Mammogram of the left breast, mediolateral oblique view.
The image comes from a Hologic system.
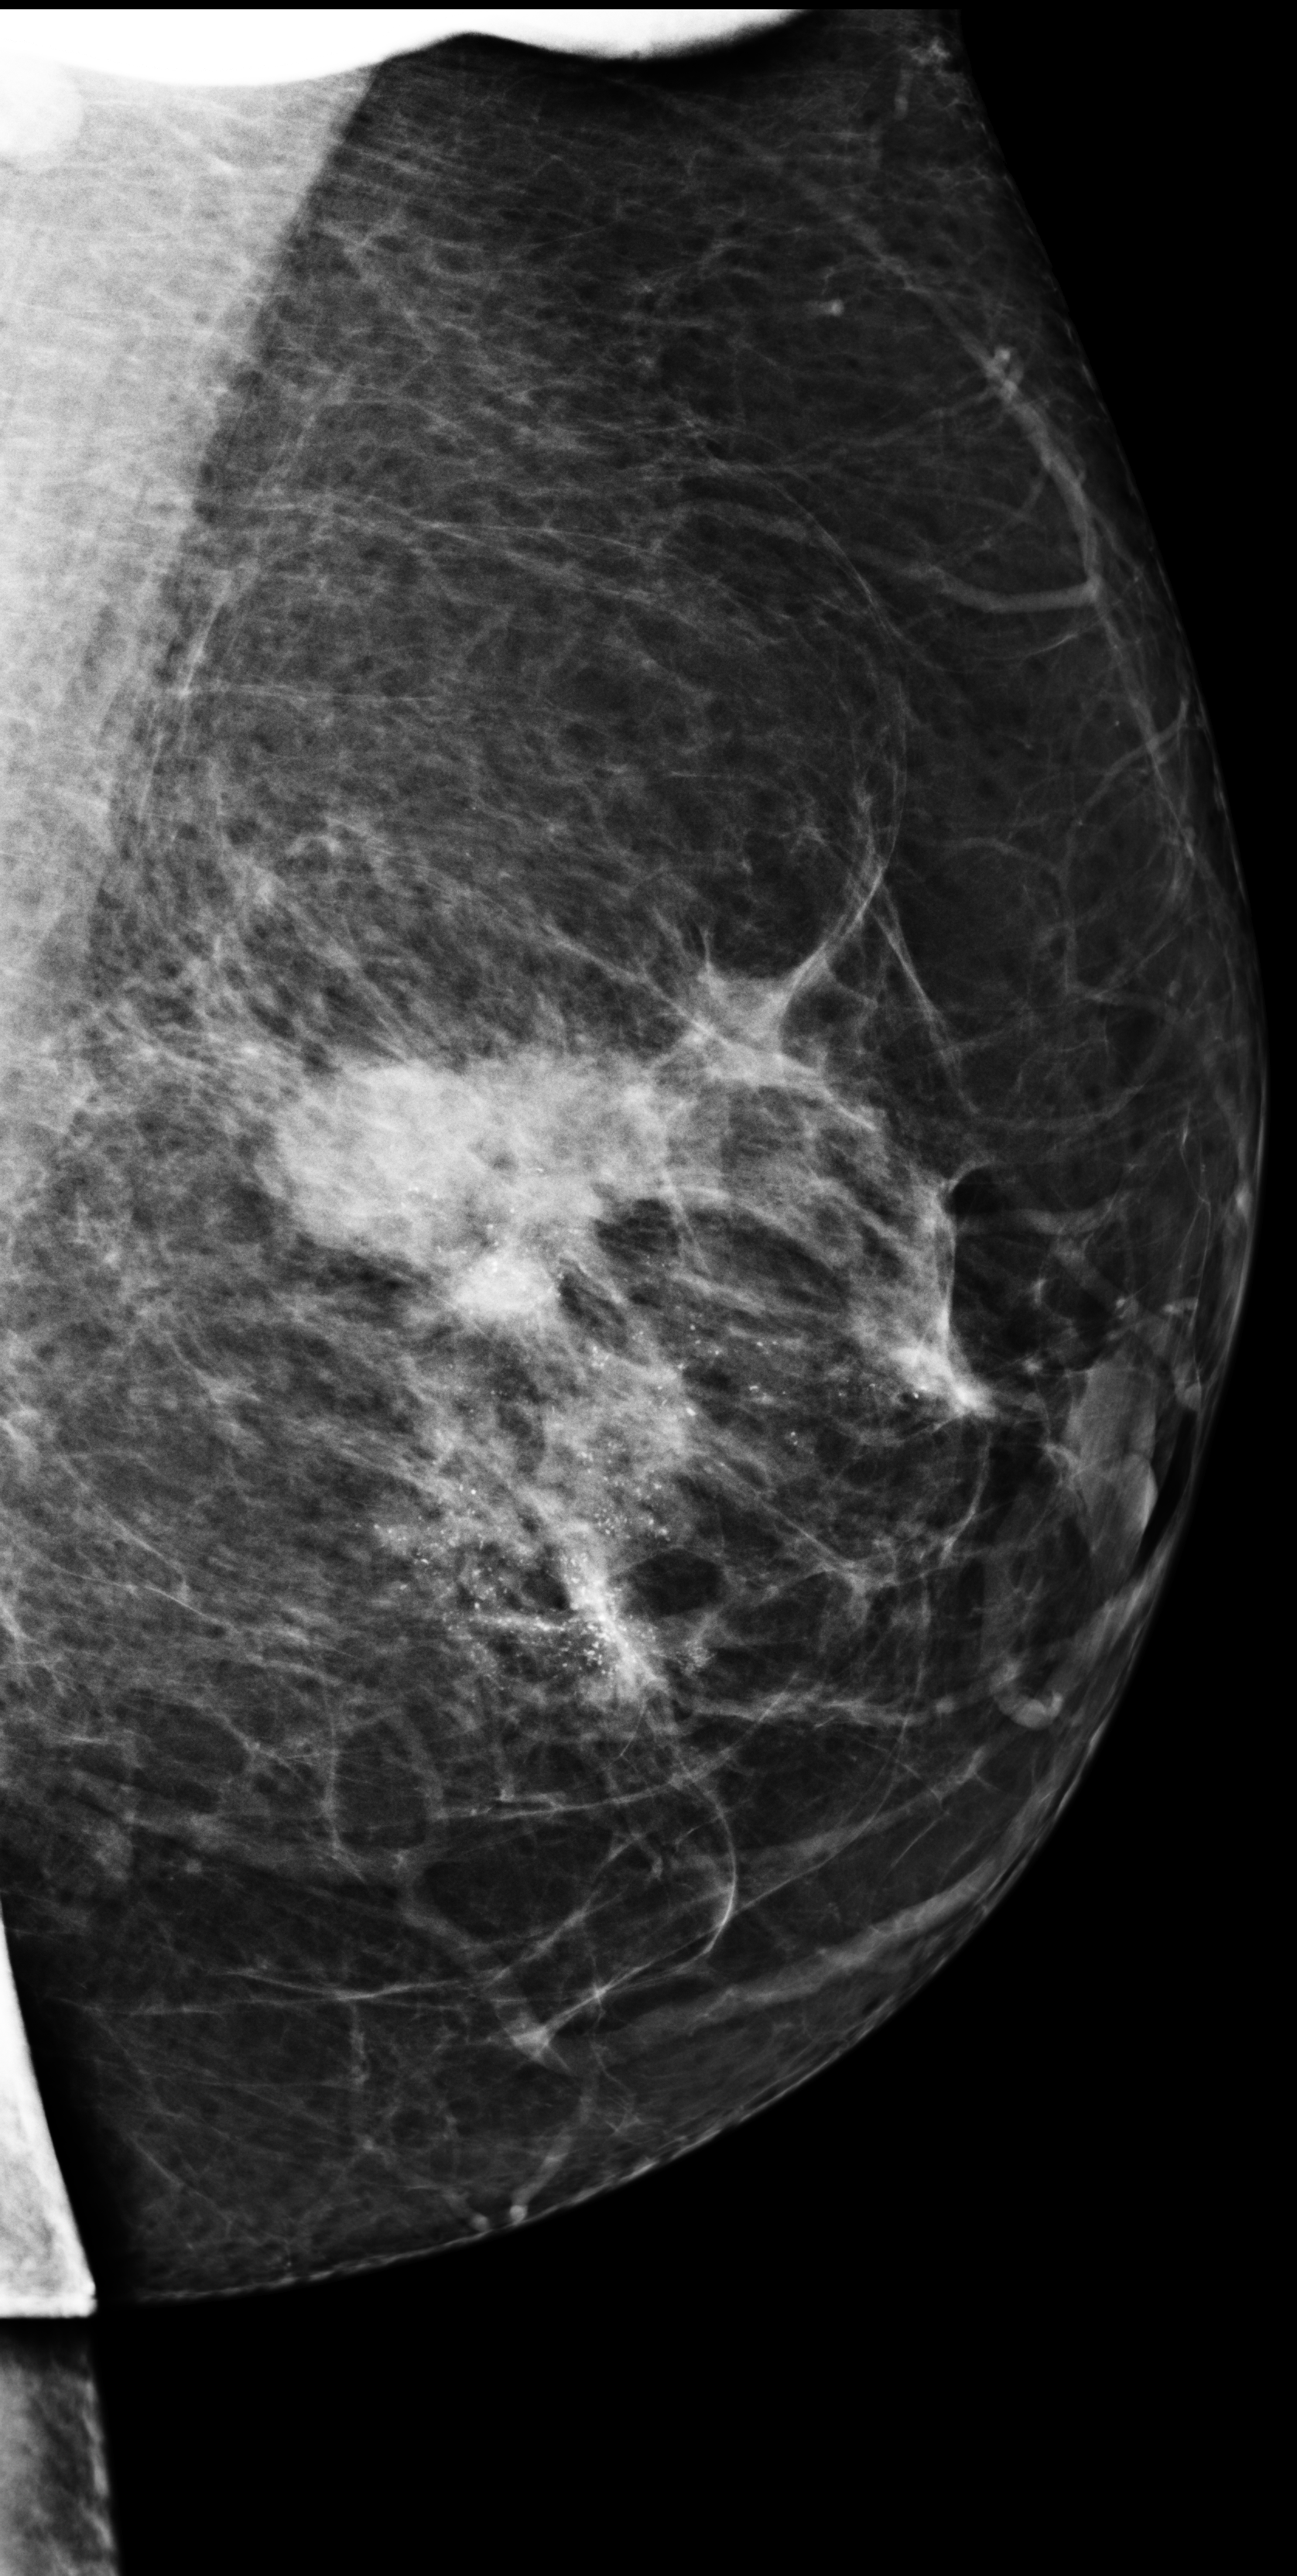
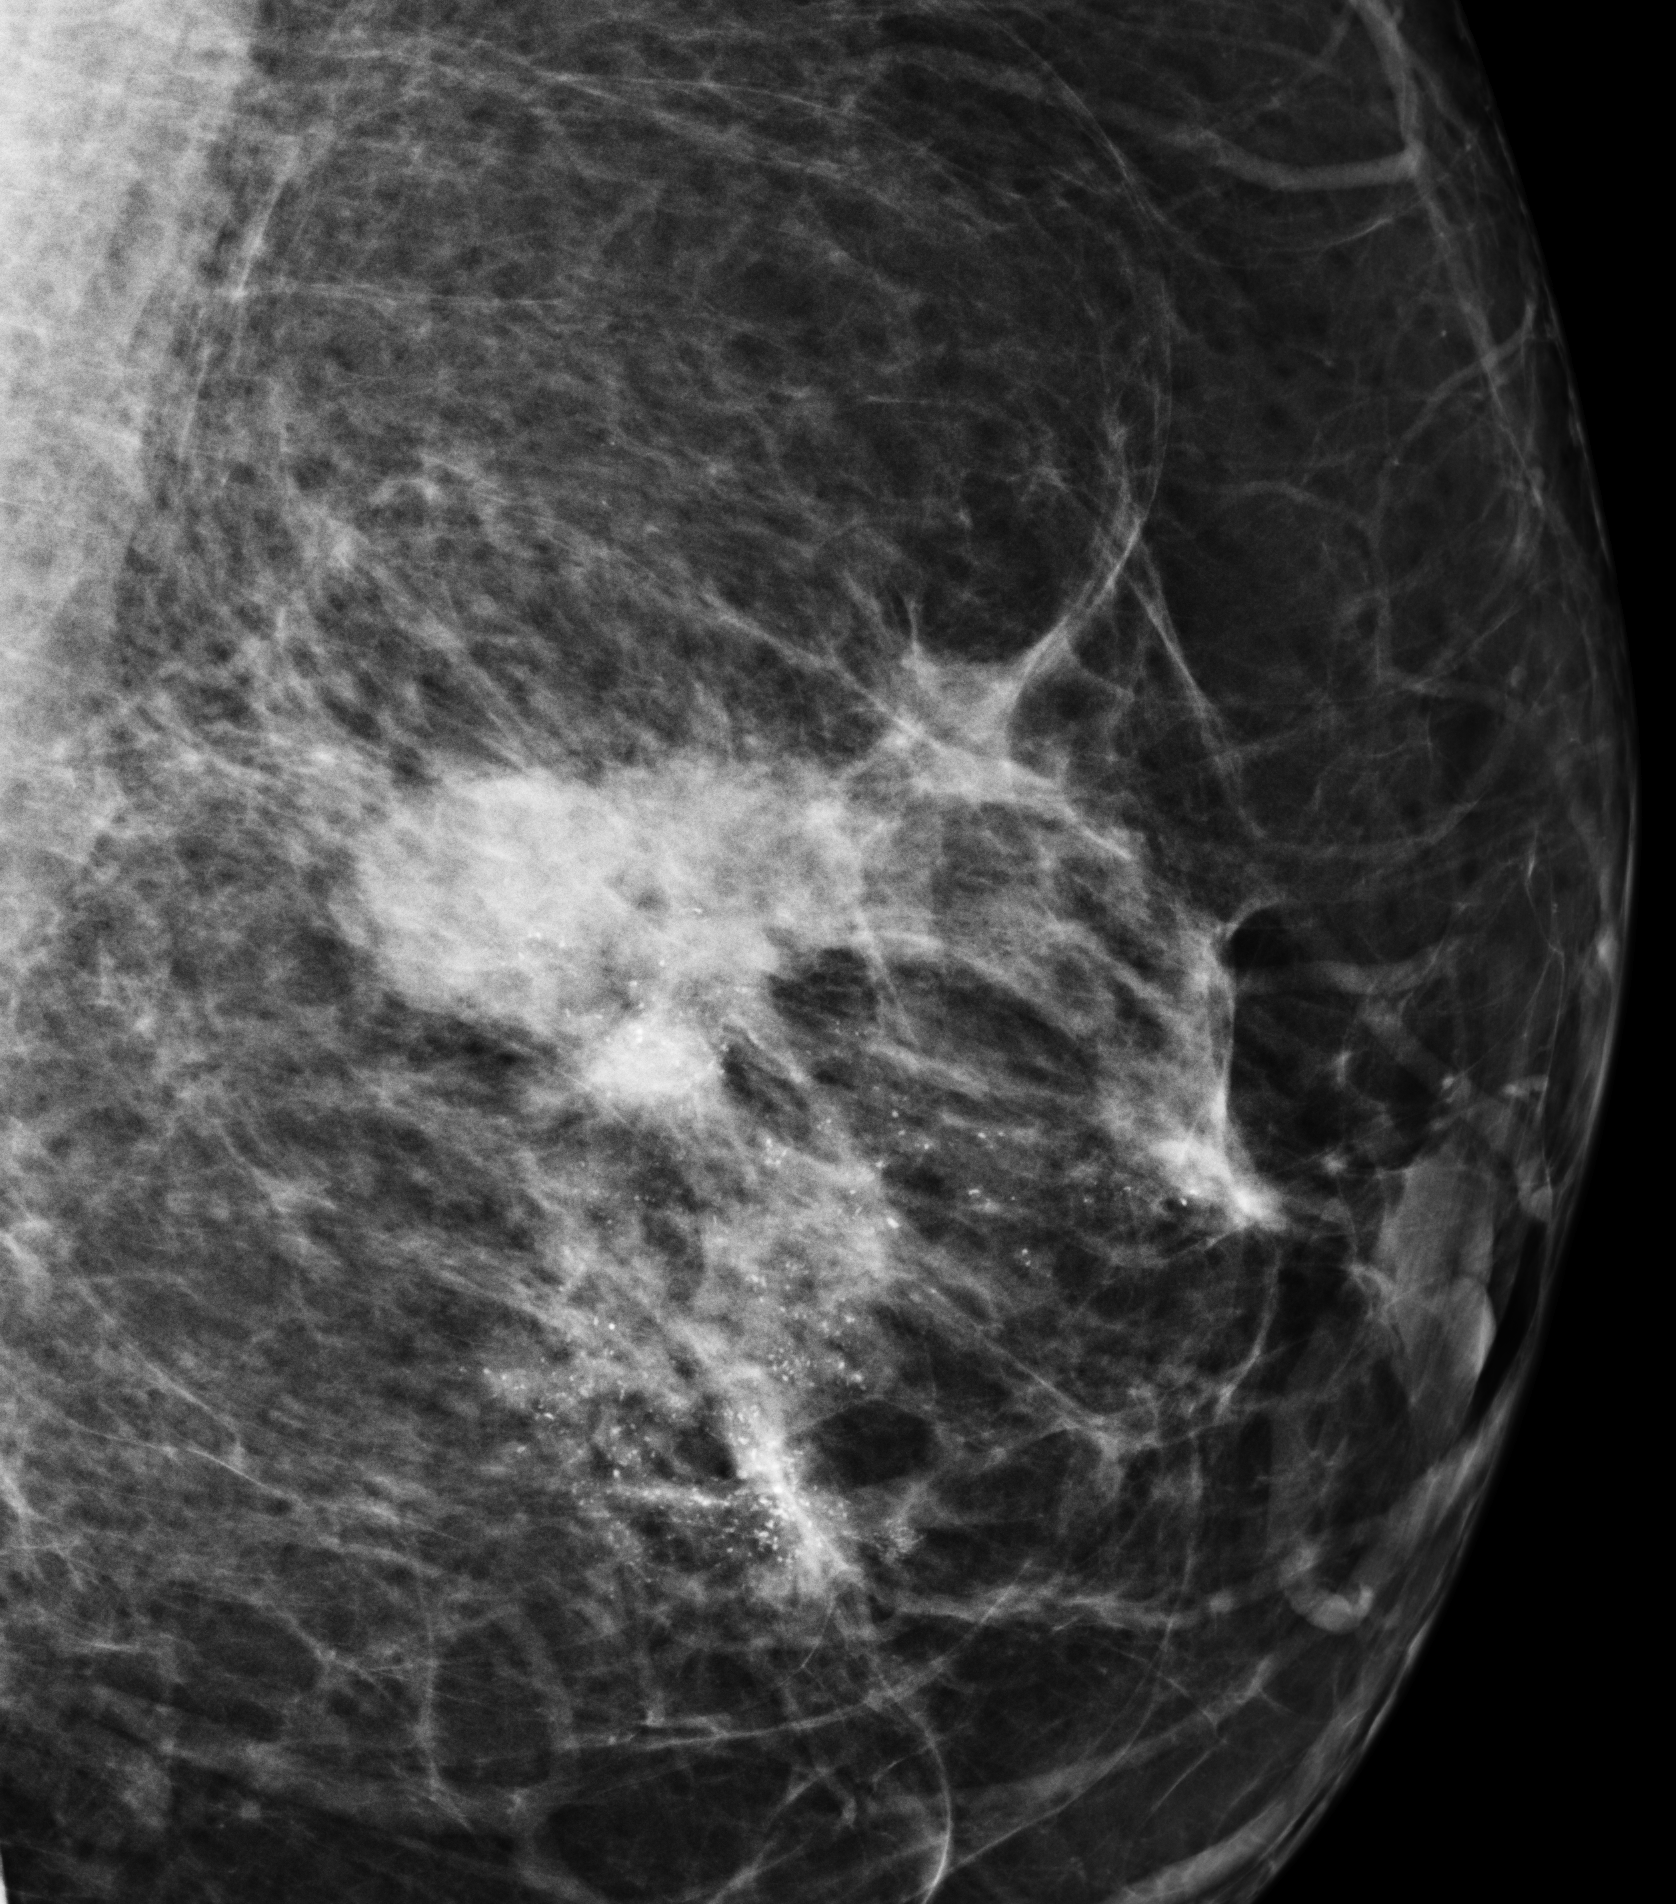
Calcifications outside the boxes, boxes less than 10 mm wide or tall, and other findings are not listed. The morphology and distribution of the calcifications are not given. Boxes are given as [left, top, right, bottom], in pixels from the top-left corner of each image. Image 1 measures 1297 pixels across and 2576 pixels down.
Microcalcifications are marked in image 1 (one box): [274, 1014, 1055, 1704].
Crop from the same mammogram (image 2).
In image 2, one box marks microcalcifications, at [354, 709, 1363, 1600].